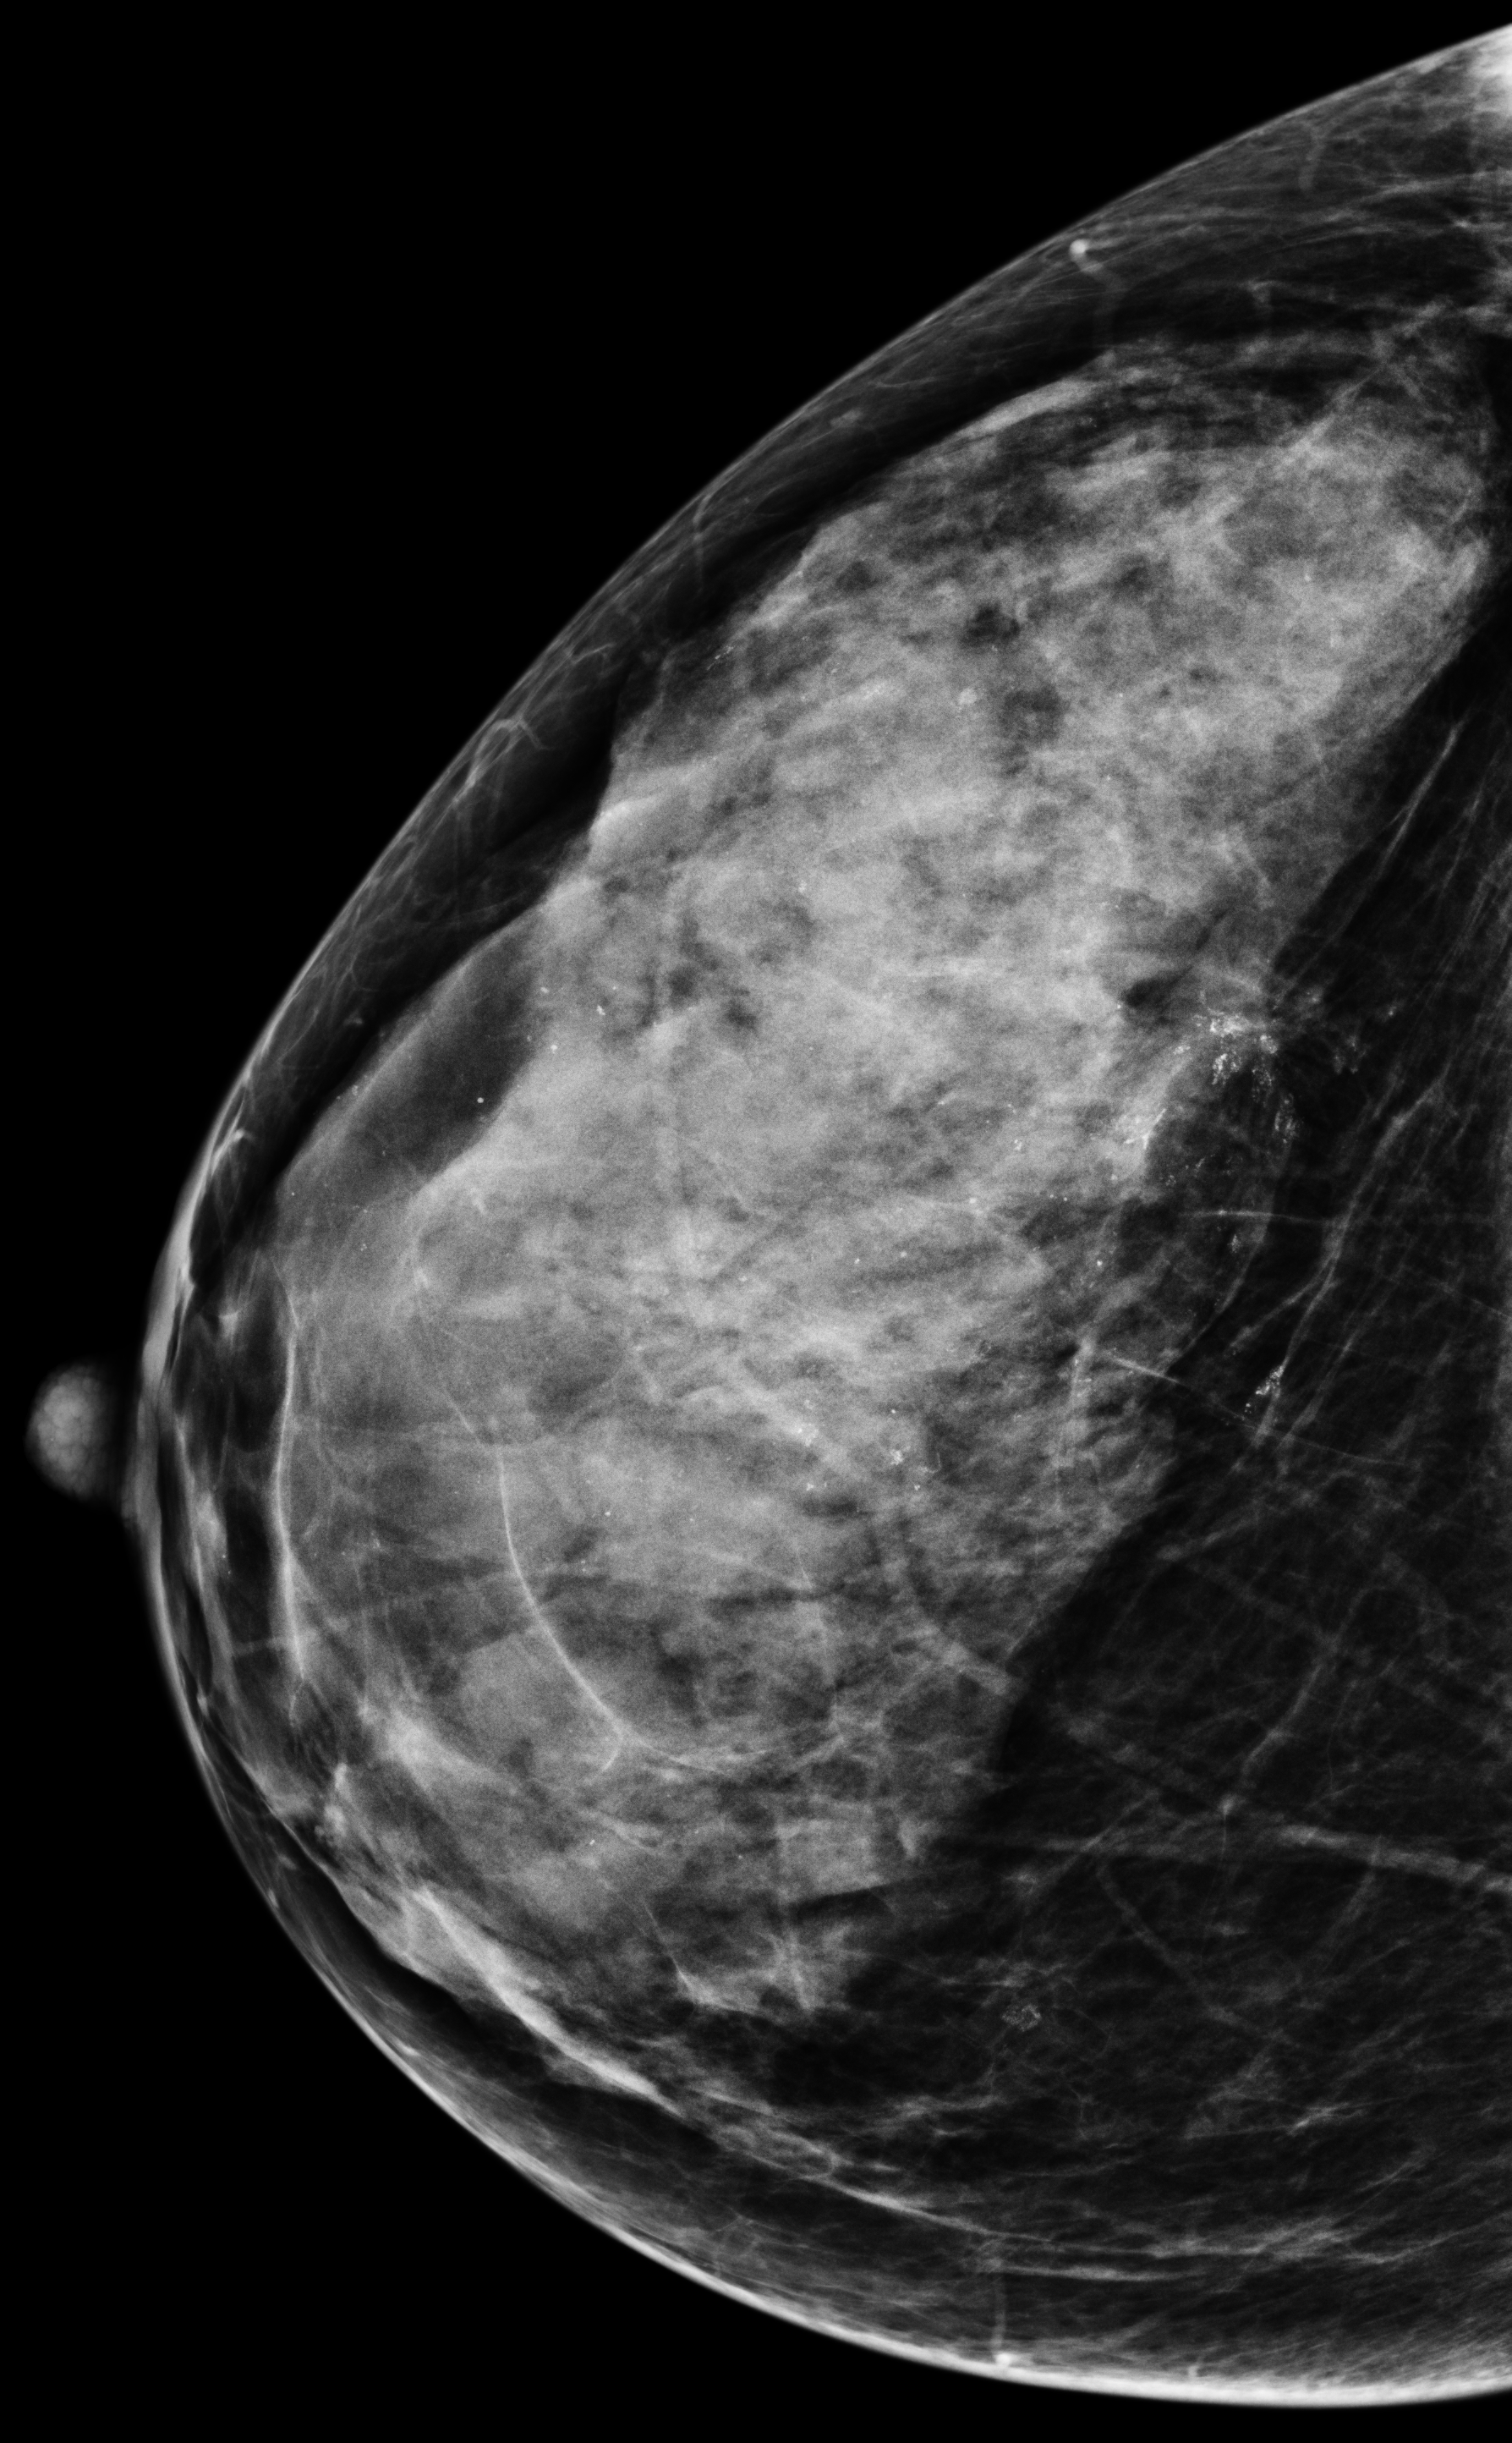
Examination: mammography. Right breast, craniocaudal (CC) view.
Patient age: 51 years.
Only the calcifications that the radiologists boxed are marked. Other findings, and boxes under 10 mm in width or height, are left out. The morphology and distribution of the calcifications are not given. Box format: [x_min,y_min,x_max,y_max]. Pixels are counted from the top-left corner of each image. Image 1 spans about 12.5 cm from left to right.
{"image": 1, "finding": "calcifications", "boxes": [[753,1122,1223,1497], [1184,955,1356,1100]], "box_sizes": ["39 x 31 mm", "14 x 12 mm"]}
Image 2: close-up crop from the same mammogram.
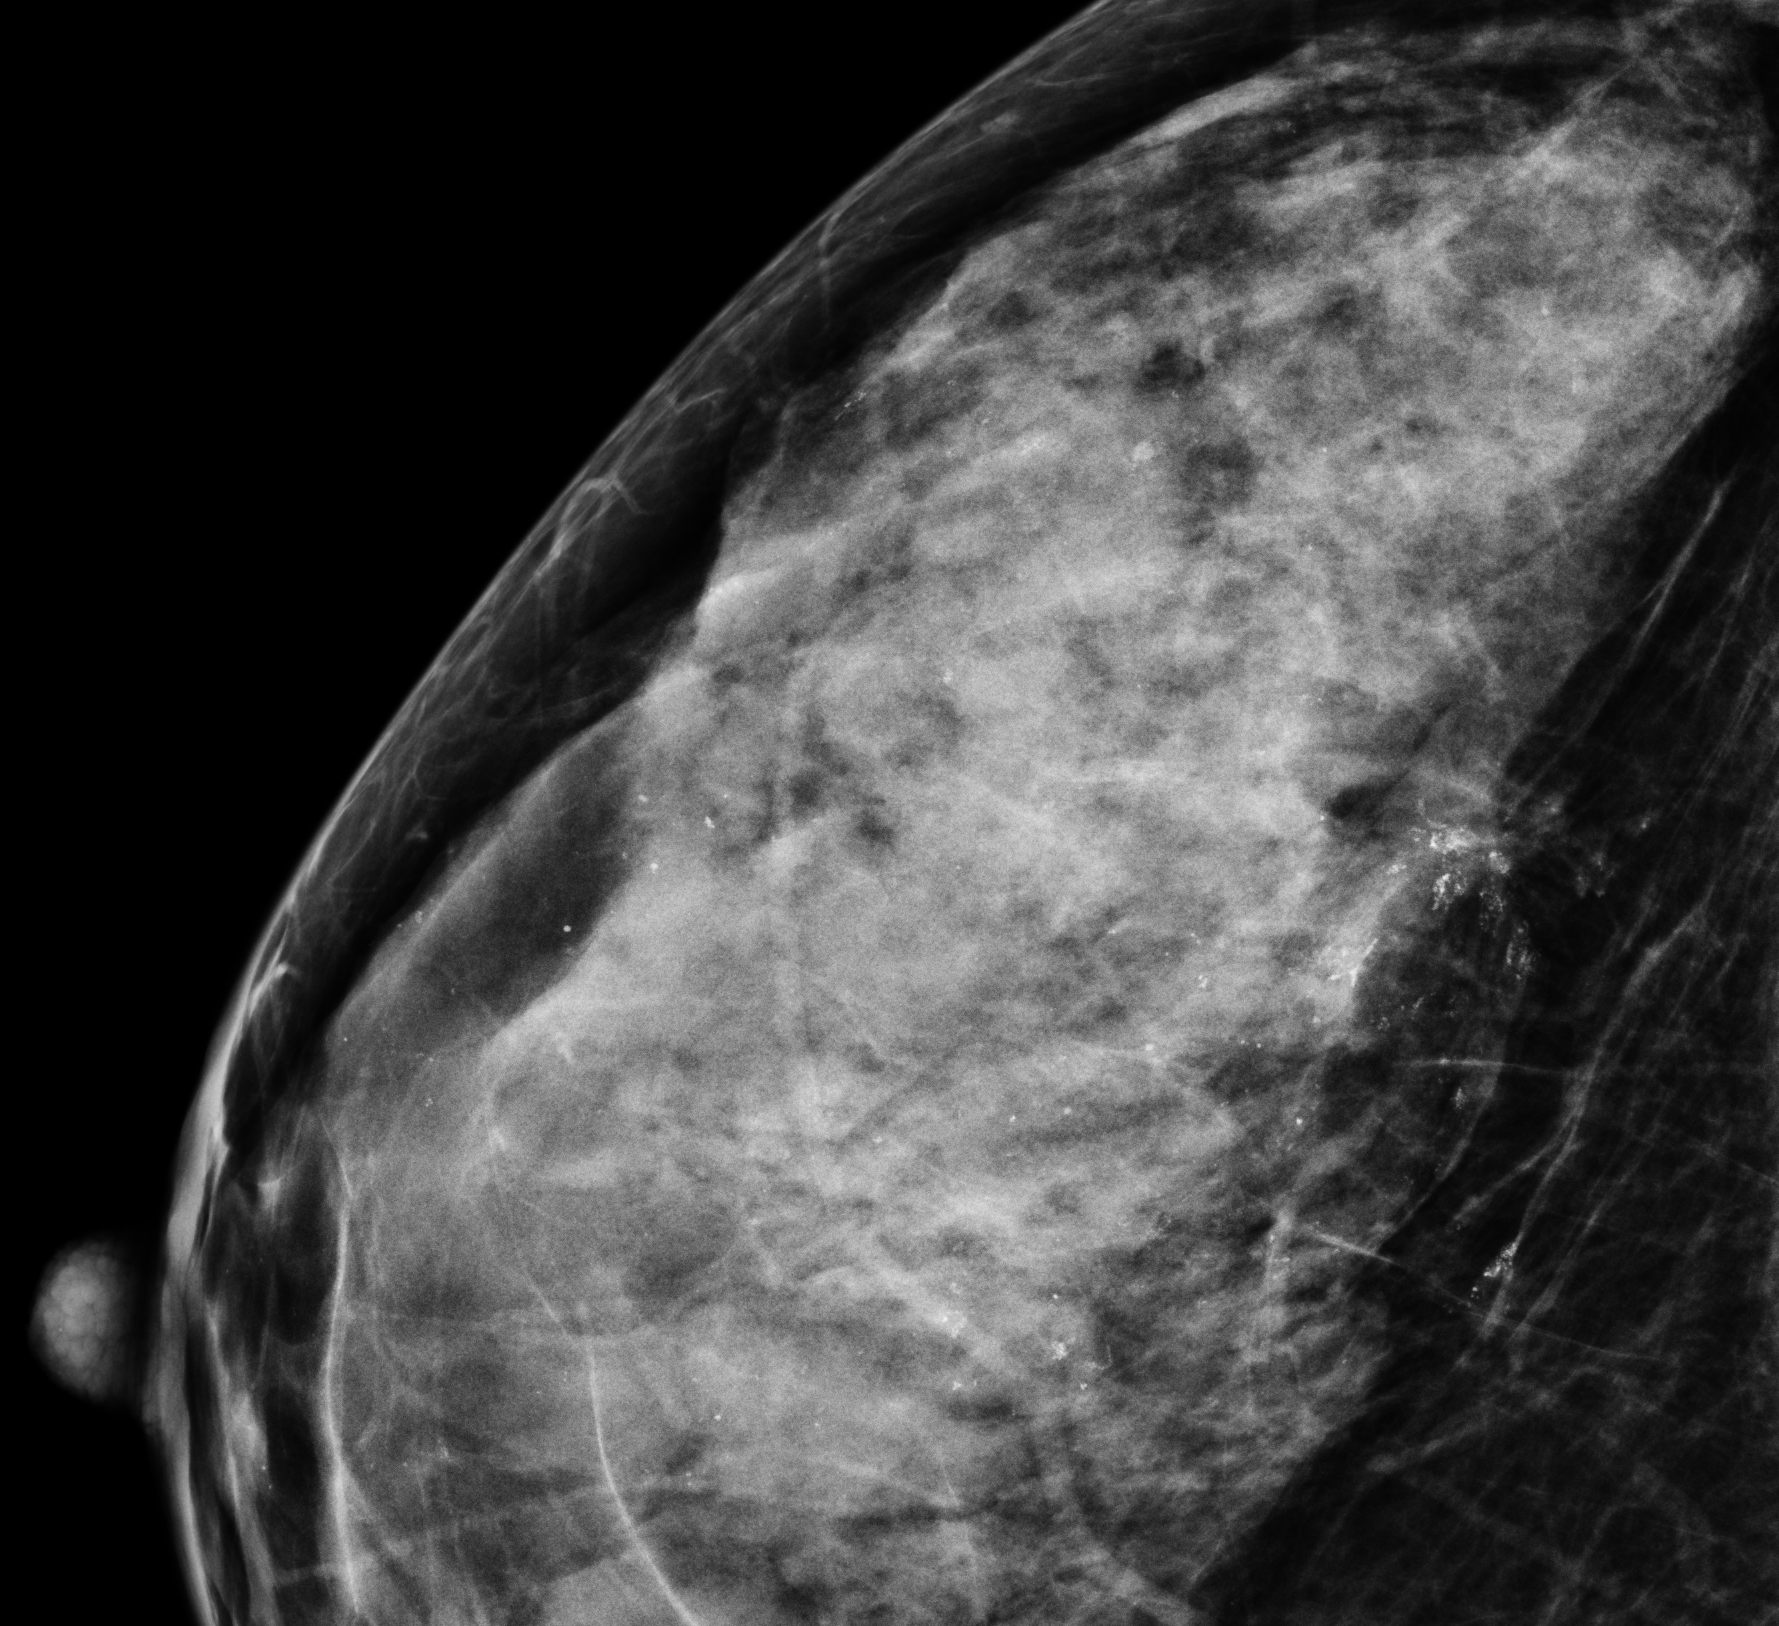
{"image": 2, "finding": "calcifications", "boxes": [[890,954,1445,1398], [1399,757,1603,928]]}